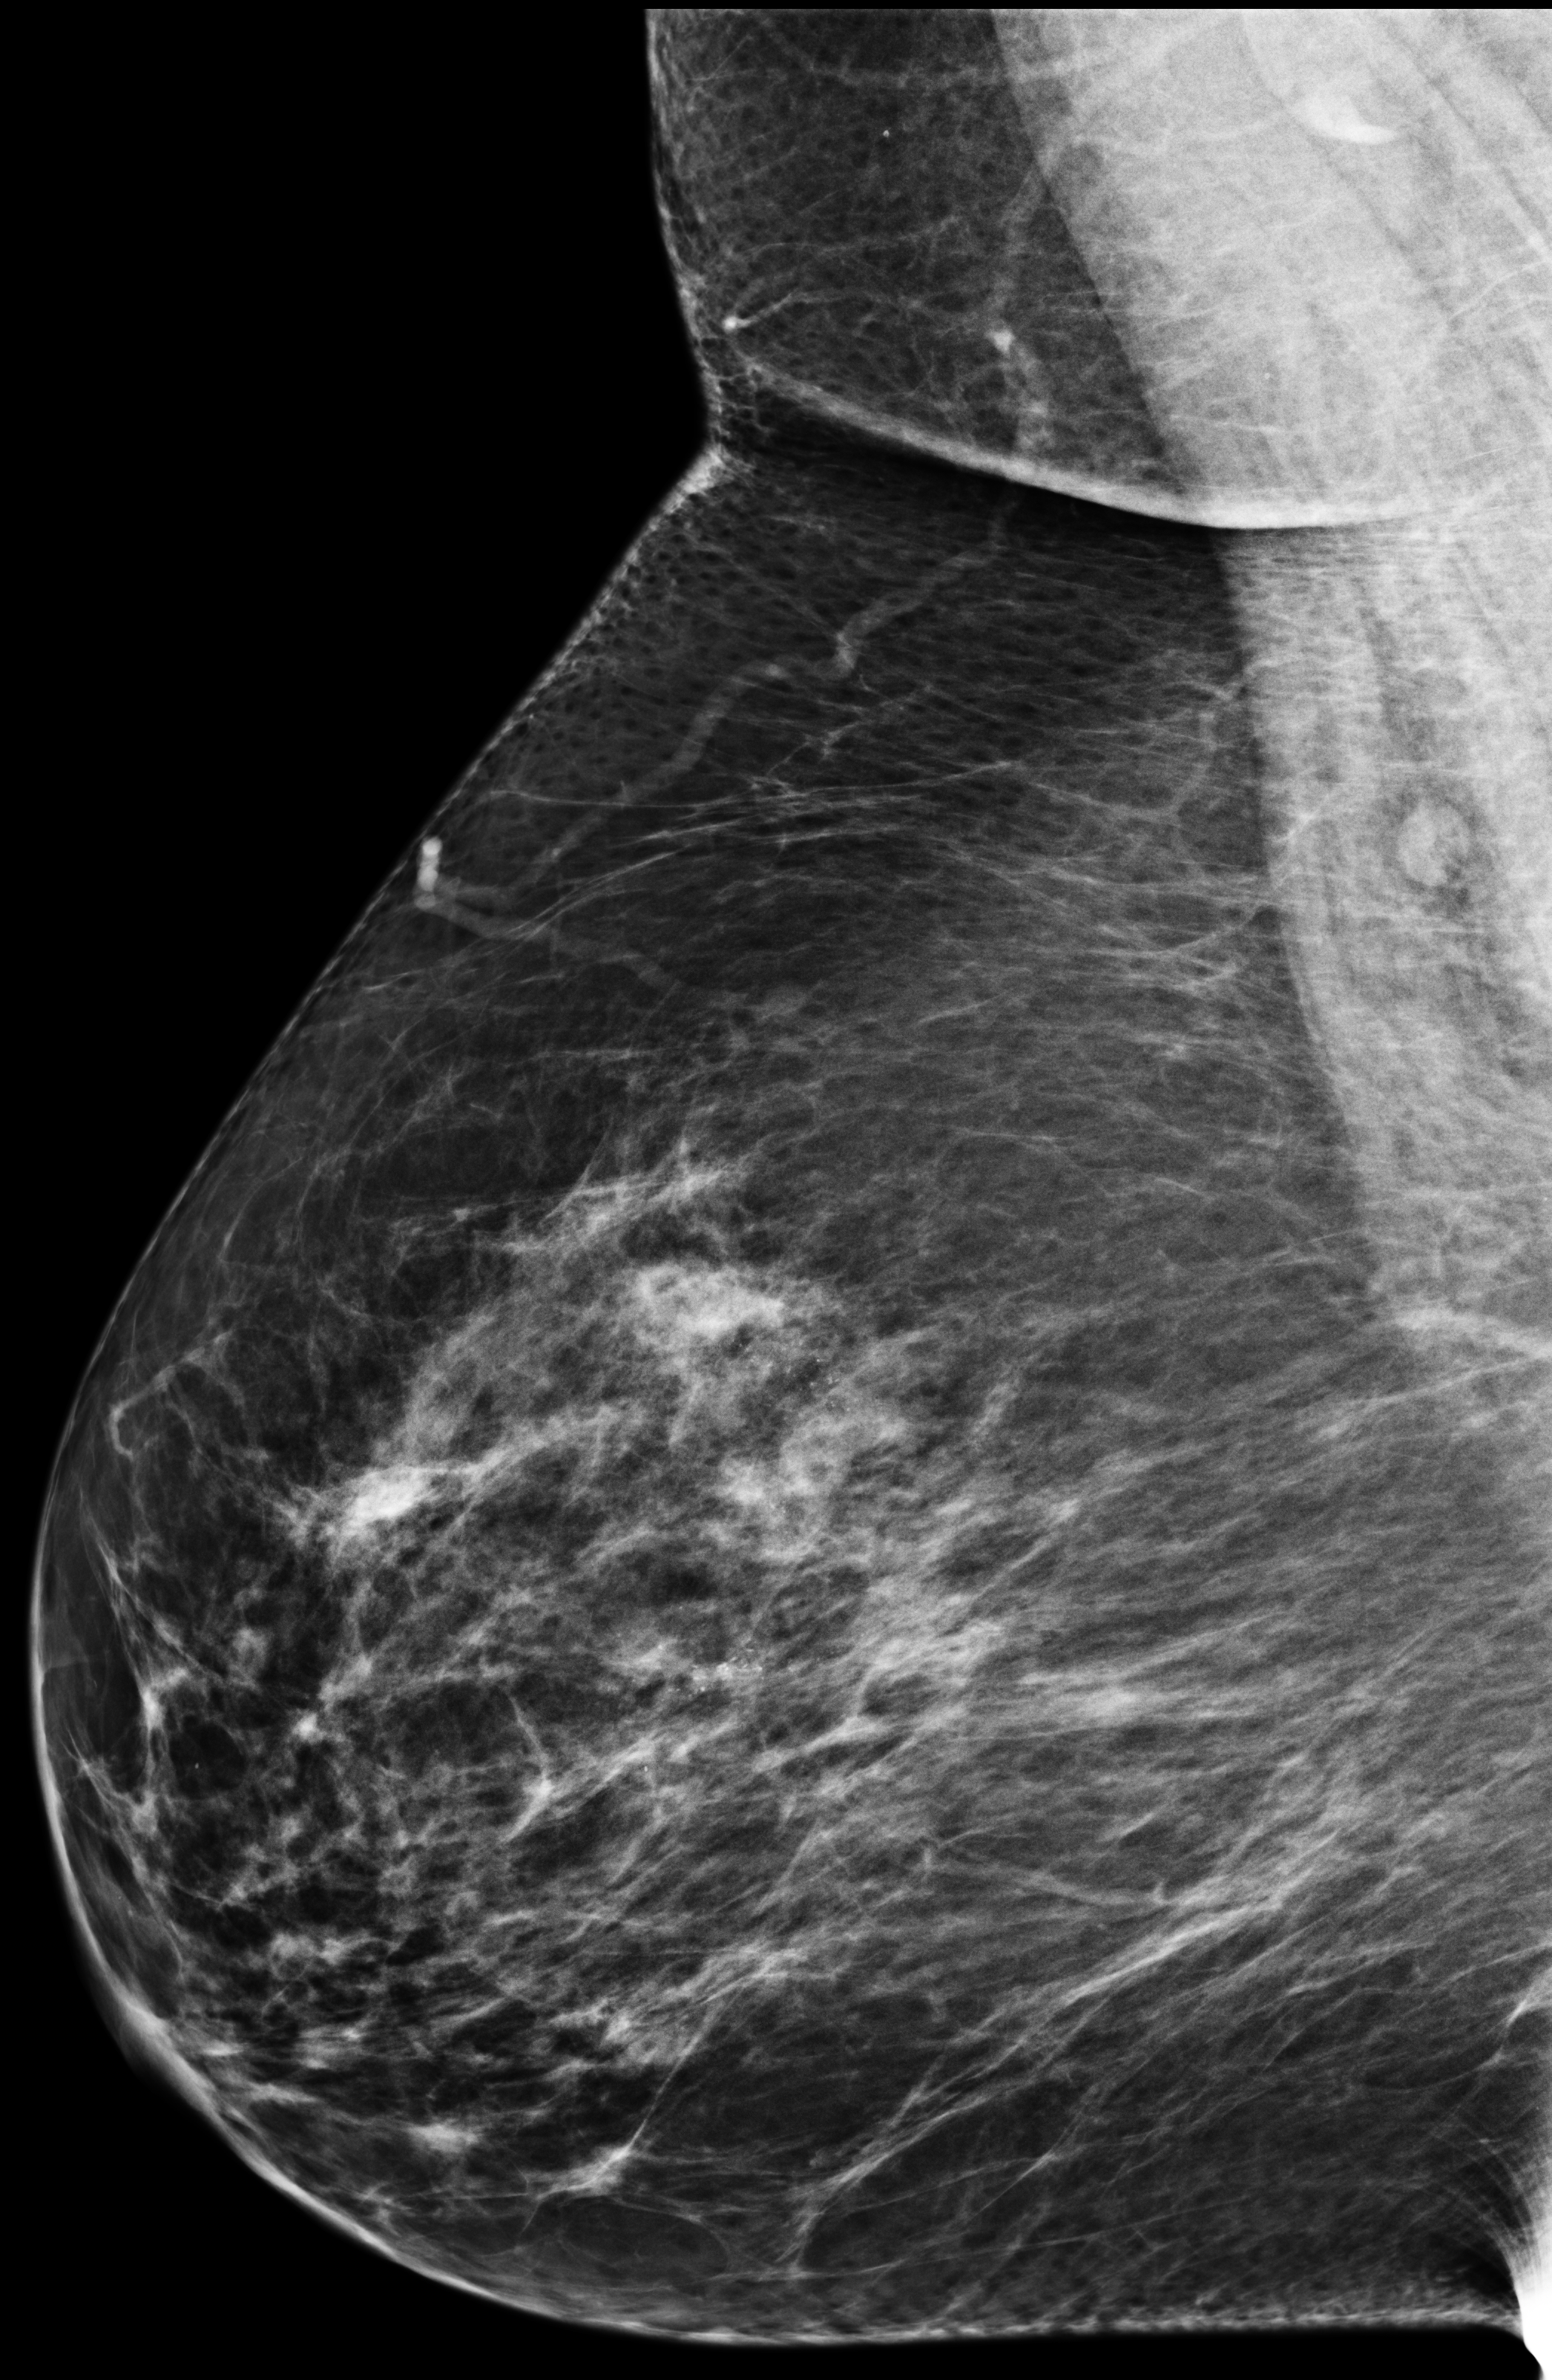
Mediolateral oblique view, right breast, digital mammogram.
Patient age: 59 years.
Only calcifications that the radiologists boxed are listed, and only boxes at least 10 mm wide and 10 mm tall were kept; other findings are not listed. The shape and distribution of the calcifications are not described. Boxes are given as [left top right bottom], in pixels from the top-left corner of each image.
Marked calcifications in image 1: [608 1604 789 1742]; [637 1270 898 1541]
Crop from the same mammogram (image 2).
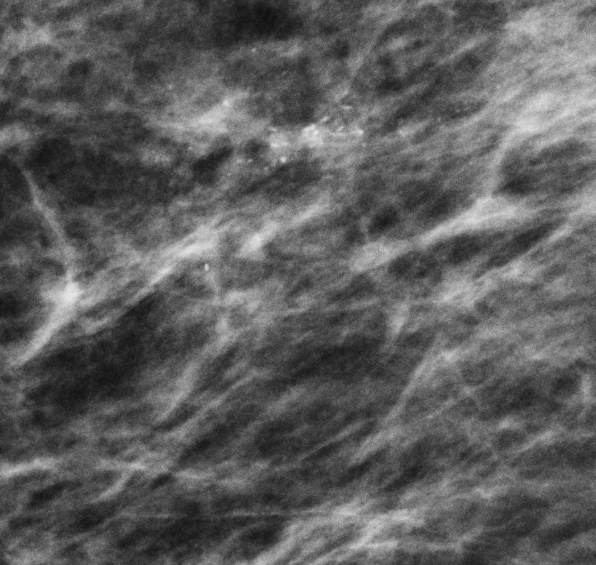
Marked calcifications in image 2: [155 45 399 231]
Image 2 contains the first of the boxes listed for image 1.
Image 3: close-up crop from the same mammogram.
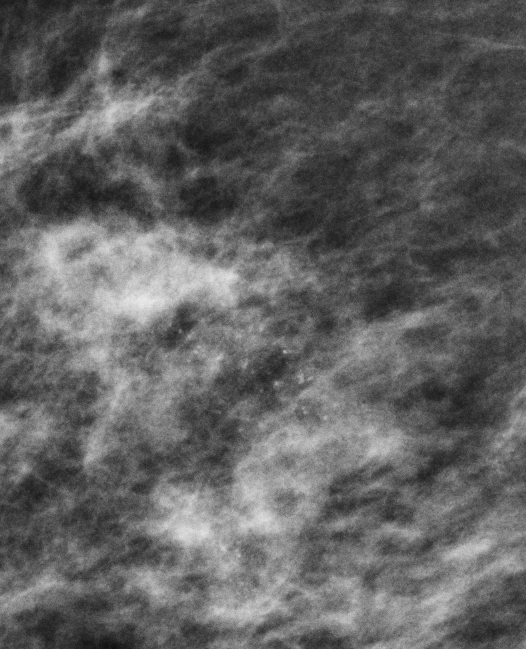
Marked calcifications in image 3: [41 230 393 595]
Image 3 contains the second of the boxes listed for image 1.